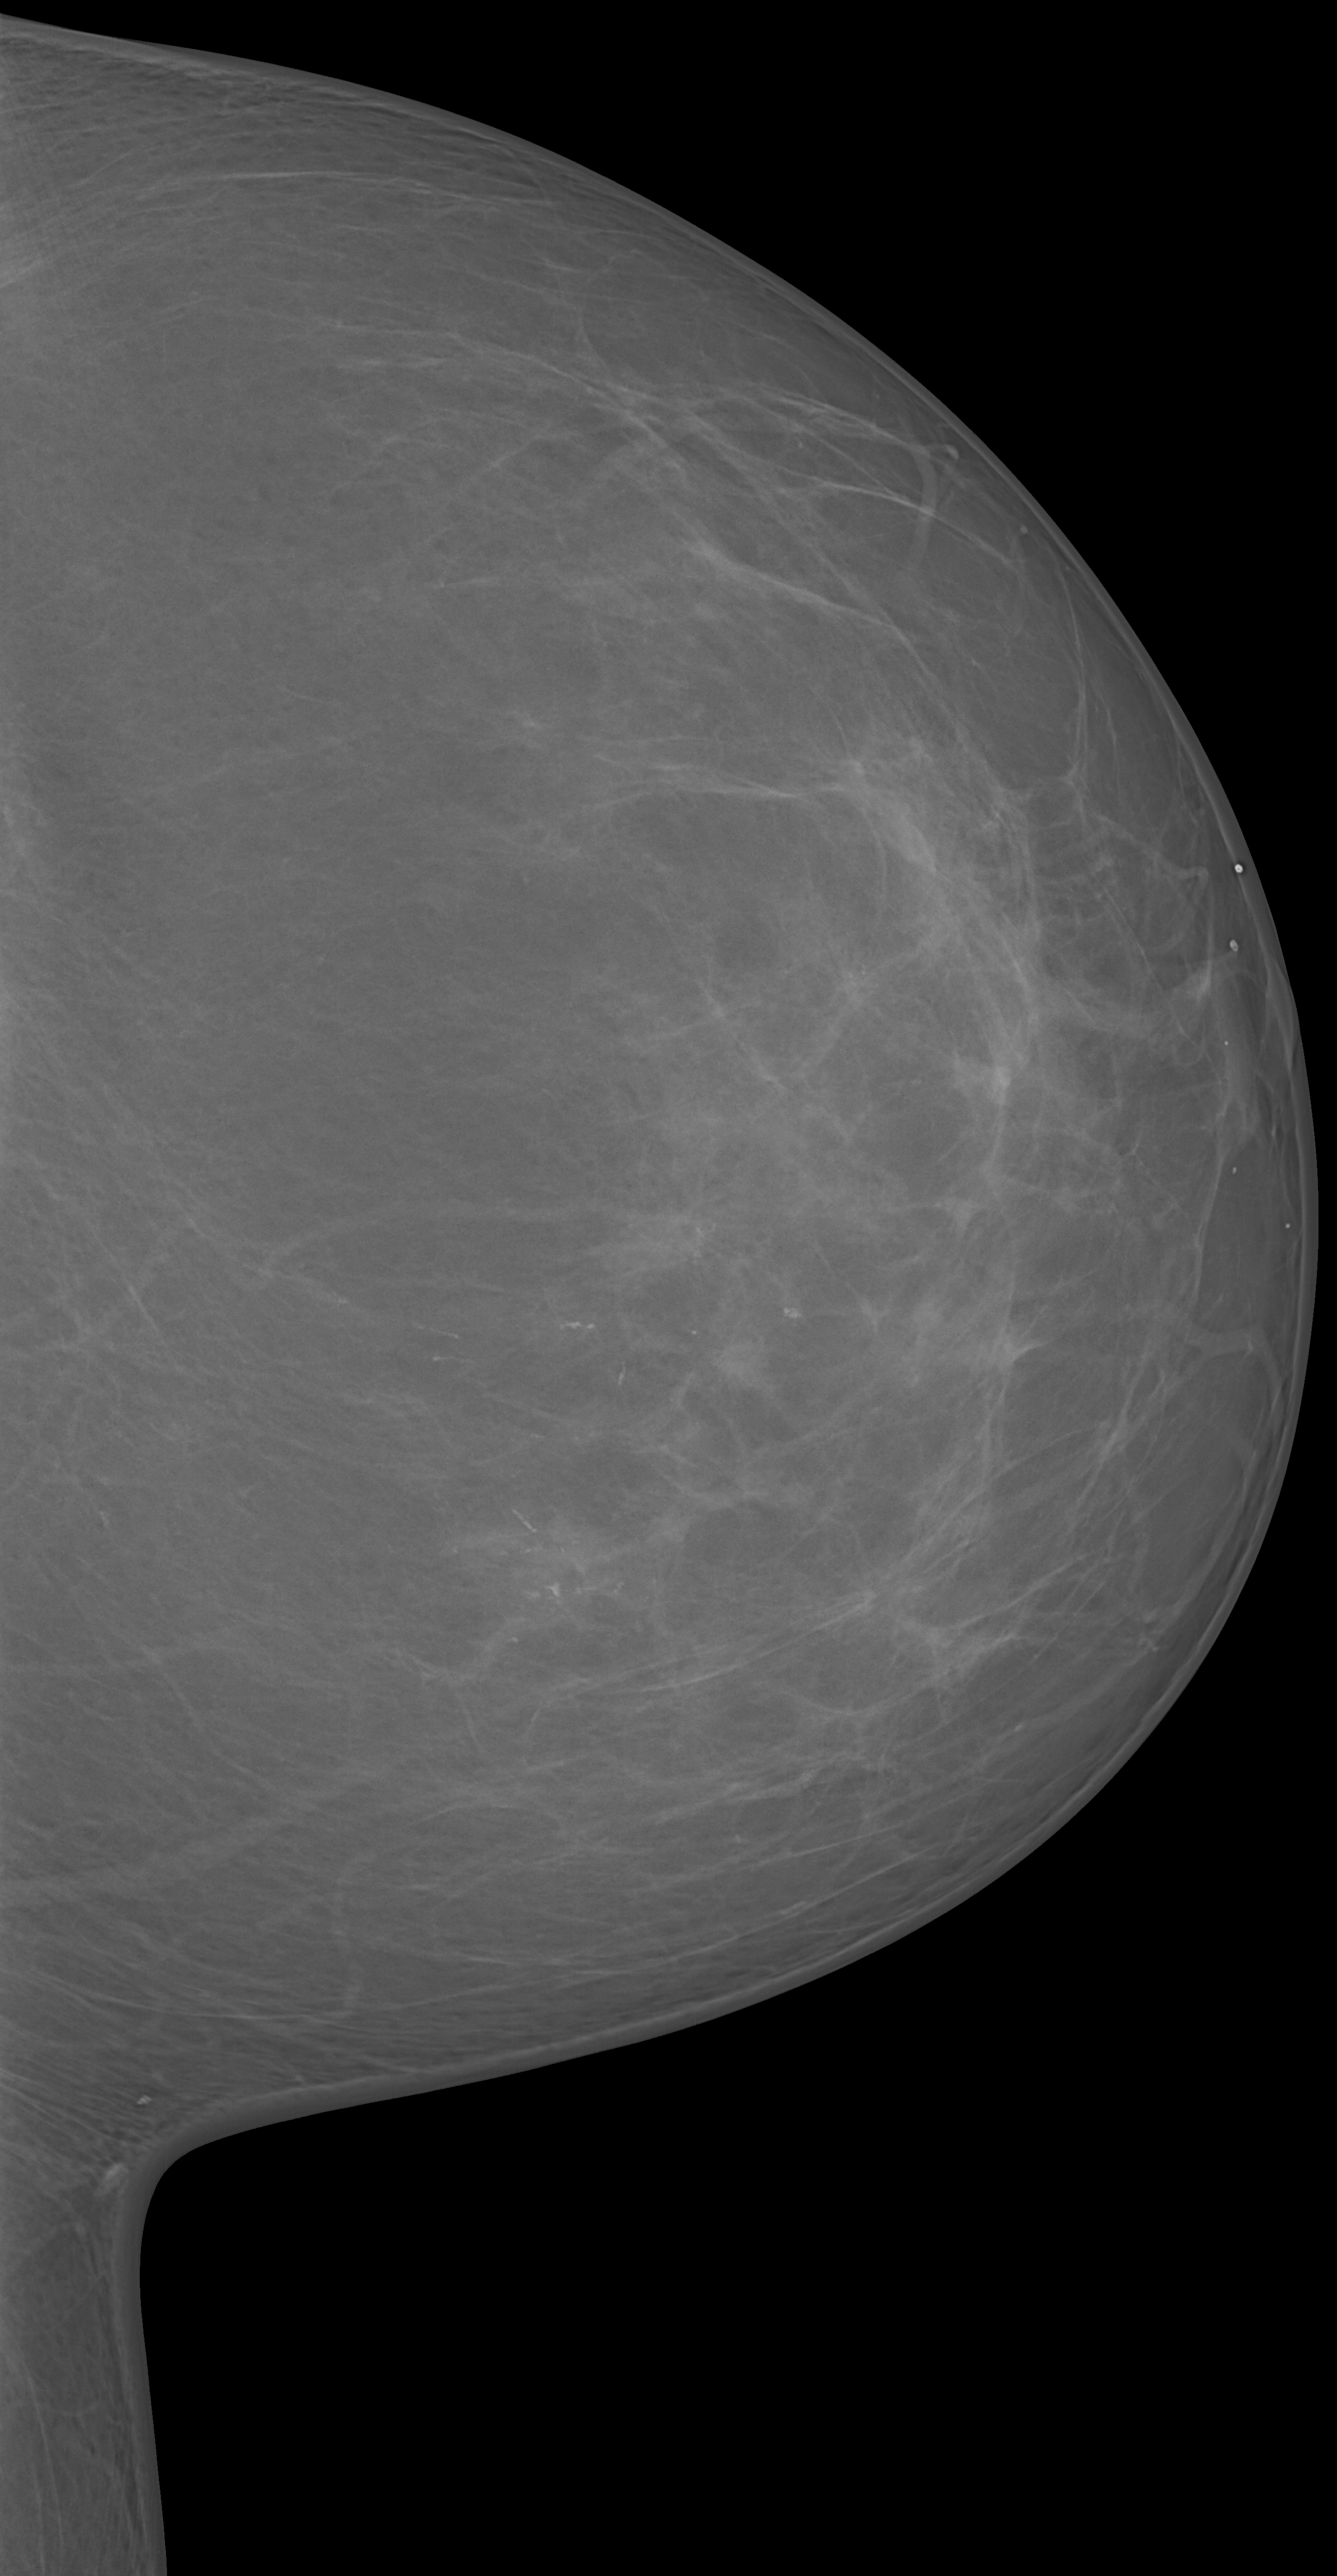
Left craniocaudal mammogram.
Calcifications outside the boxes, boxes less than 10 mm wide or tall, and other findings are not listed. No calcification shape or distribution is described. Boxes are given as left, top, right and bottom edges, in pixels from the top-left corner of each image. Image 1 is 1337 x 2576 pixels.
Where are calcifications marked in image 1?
In image 1, one box marks microcalcifications, at (left=398, top=1315, right=675, bottom=1660).
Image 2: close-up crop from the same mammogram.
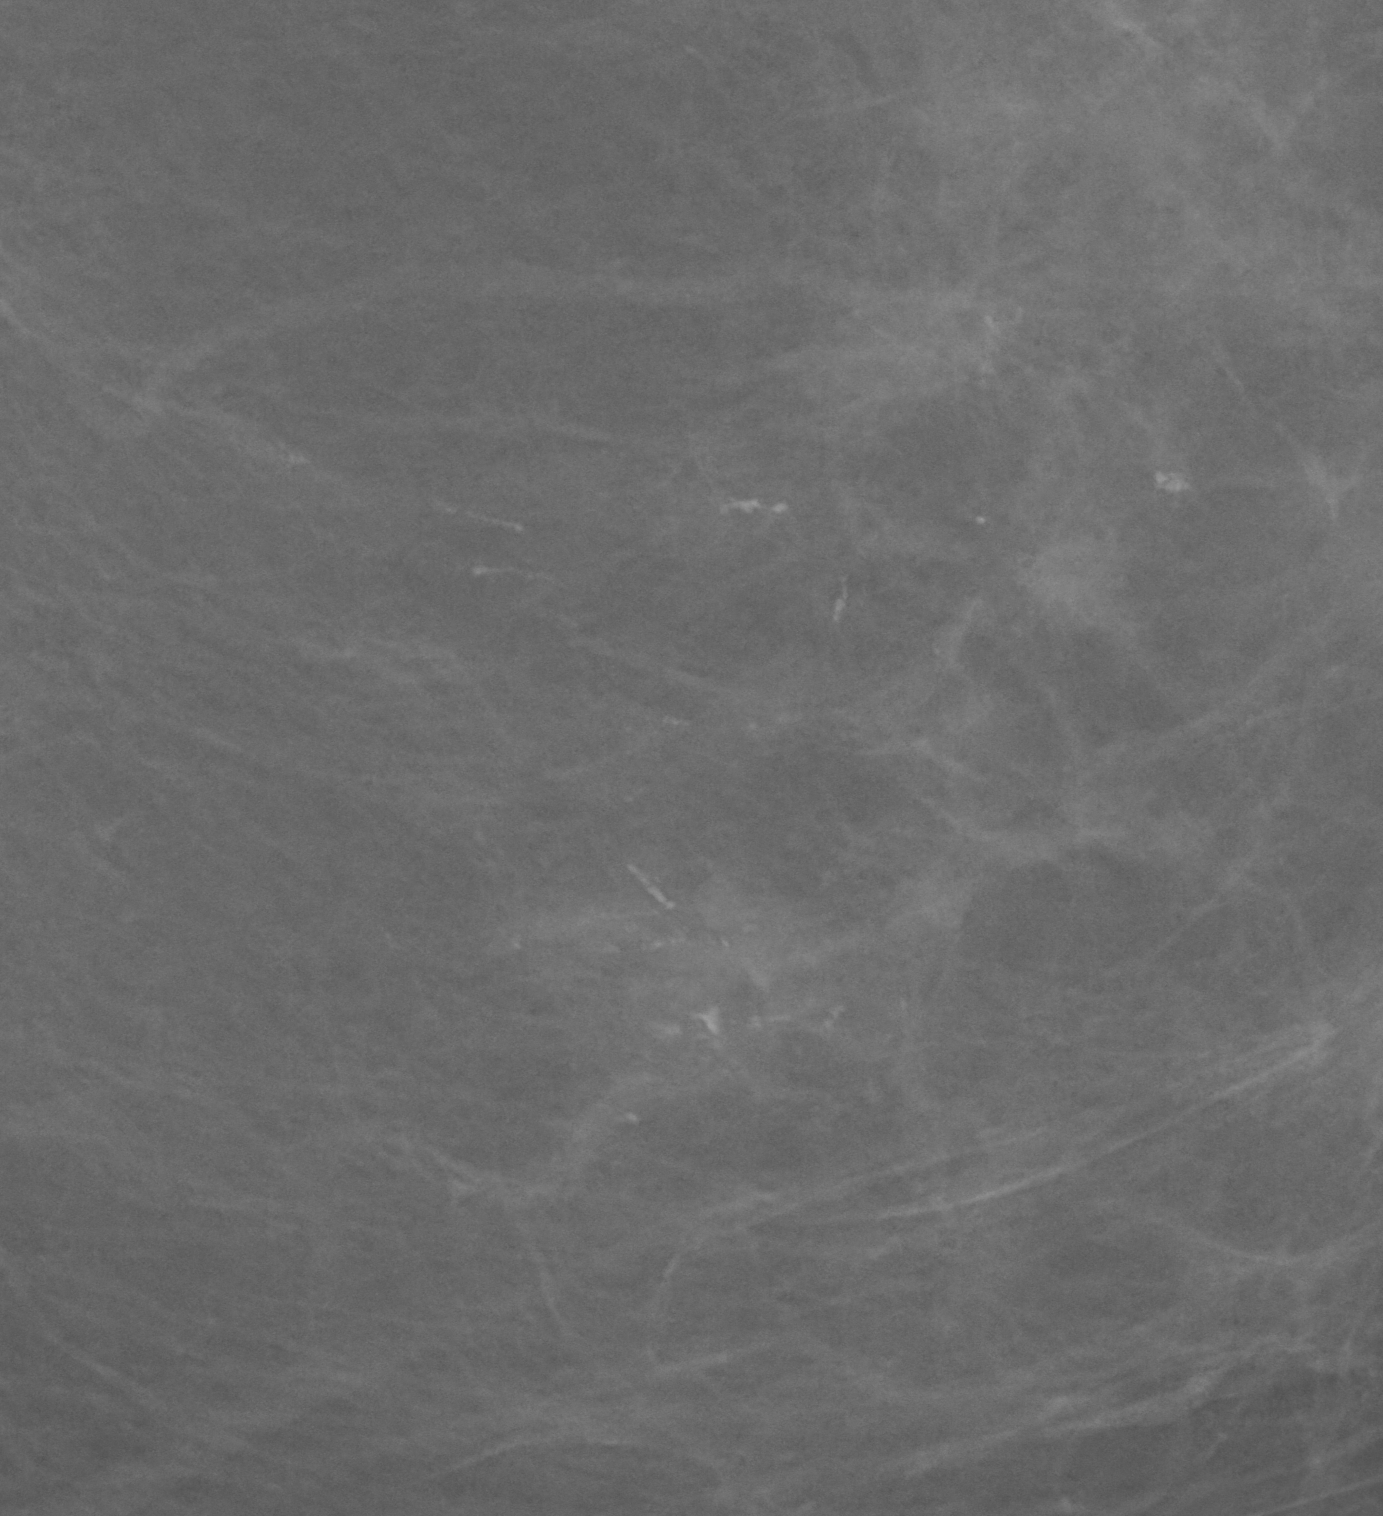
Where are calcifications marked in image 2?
The marked calcifications lie within (left=404, top=486, right=944, bottom=1158) in image 2.